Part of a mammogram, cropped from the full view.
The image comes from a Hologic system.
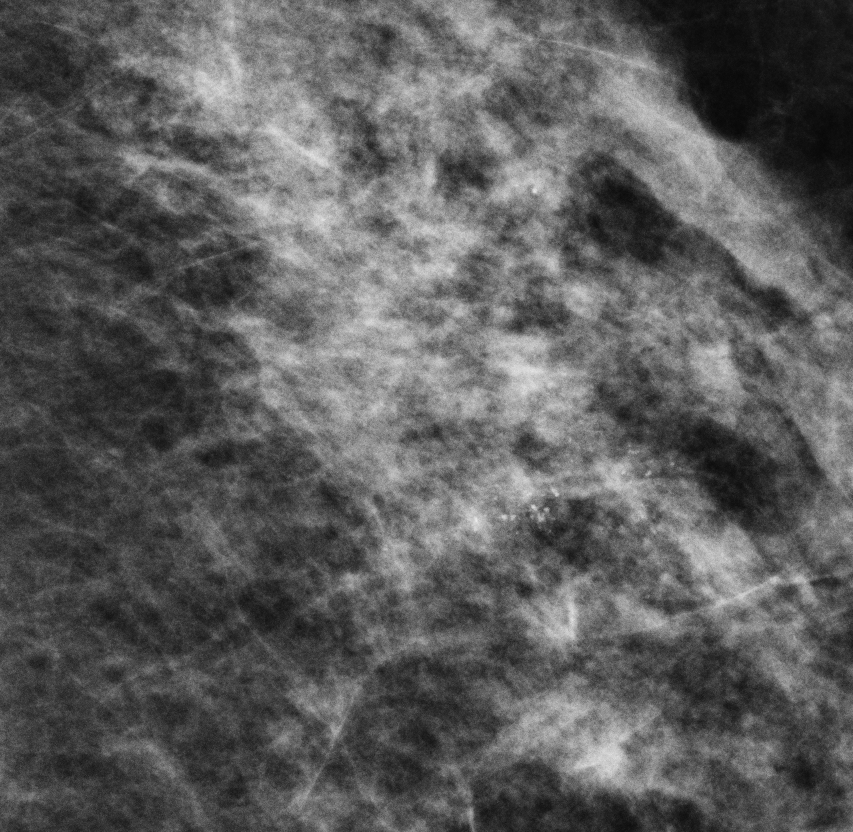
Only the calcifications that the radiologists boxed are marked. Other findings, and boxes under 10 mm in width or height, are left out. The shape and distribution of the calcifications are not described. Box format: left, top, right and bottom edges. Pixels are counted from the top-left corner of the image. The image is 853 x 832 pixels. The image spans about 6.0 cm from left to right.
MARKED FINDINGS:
Microcalcifications are marked (one box): (left=493, top=394, right=690, bottom=540).
The box measures about 14 x 10 mm (width x height).